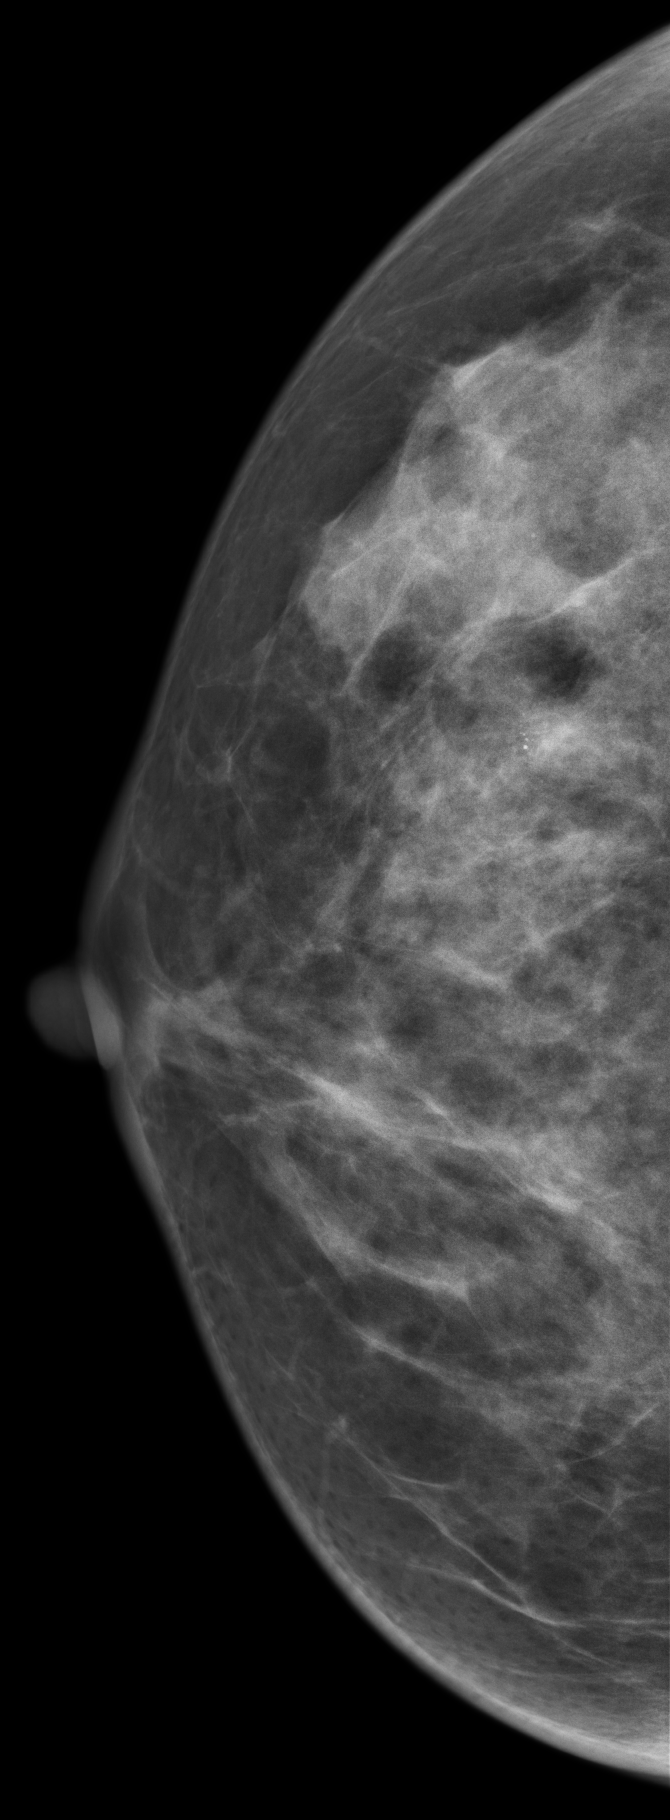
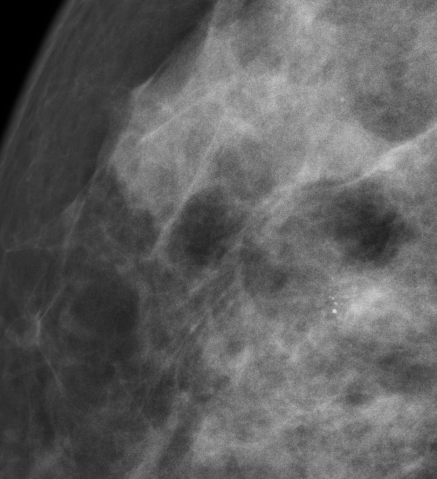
This is the craniocaudal view of the right breast.
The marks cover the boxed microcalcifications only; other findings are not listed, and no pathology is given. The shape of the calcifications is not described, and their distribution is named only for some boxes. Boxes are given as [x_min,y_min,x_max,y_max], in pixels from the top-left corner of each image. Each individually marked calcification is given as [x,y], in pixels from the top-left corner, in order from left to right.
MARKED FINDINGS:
In image 1, one box marks microcalcifications, at [485,701,564,773].
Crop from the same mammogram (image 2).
Marked in image 2: microcalcifications, at [294,265,373,337].
The radiologists marked 3 calcifications individually in image 2, at [333,298], [334,311], [335,303].